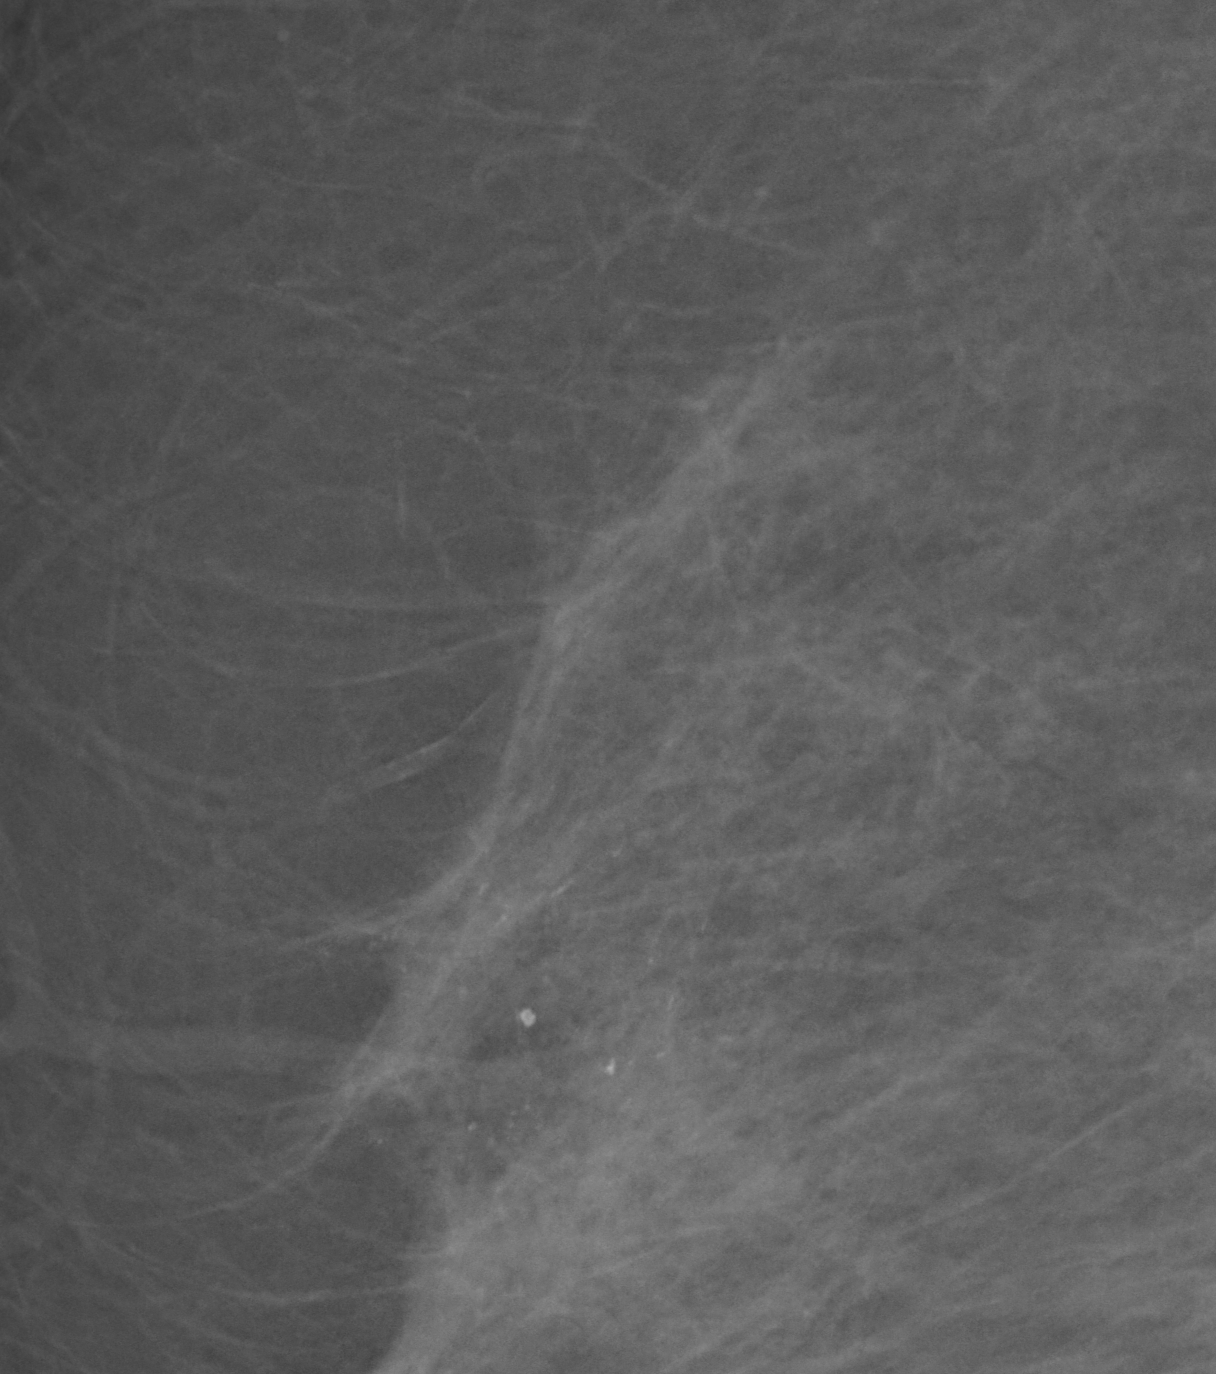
Cropped detail of a digital mammogram.
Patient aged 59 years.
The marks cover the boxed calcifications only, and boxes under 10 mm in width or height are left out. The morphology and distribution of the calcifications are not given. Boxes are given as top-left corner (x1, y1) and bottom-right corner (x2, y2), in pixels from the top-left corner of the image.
In the image, one box marks microcalcifications, at {"x1": 363, "y1": 863, "x2": 713, "y2": 1190}.